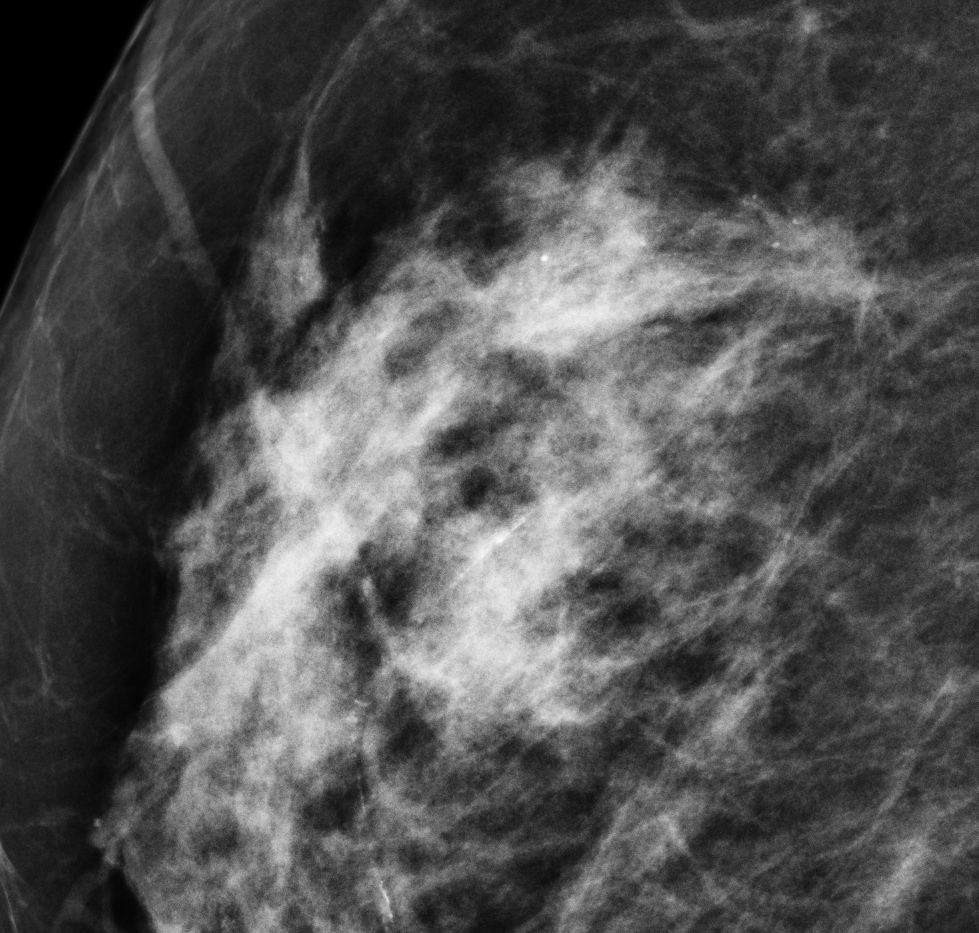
Close-up crop from a mammogram.
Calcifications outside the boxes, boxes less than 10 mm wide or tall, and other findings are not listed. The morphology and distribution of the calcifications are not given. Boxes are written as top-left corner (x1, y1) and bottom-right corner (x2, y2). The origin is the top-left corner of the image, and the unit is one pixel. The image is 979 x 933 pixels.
Marked calcifications: (x1=669, y1=187, x2=910, y2=359)